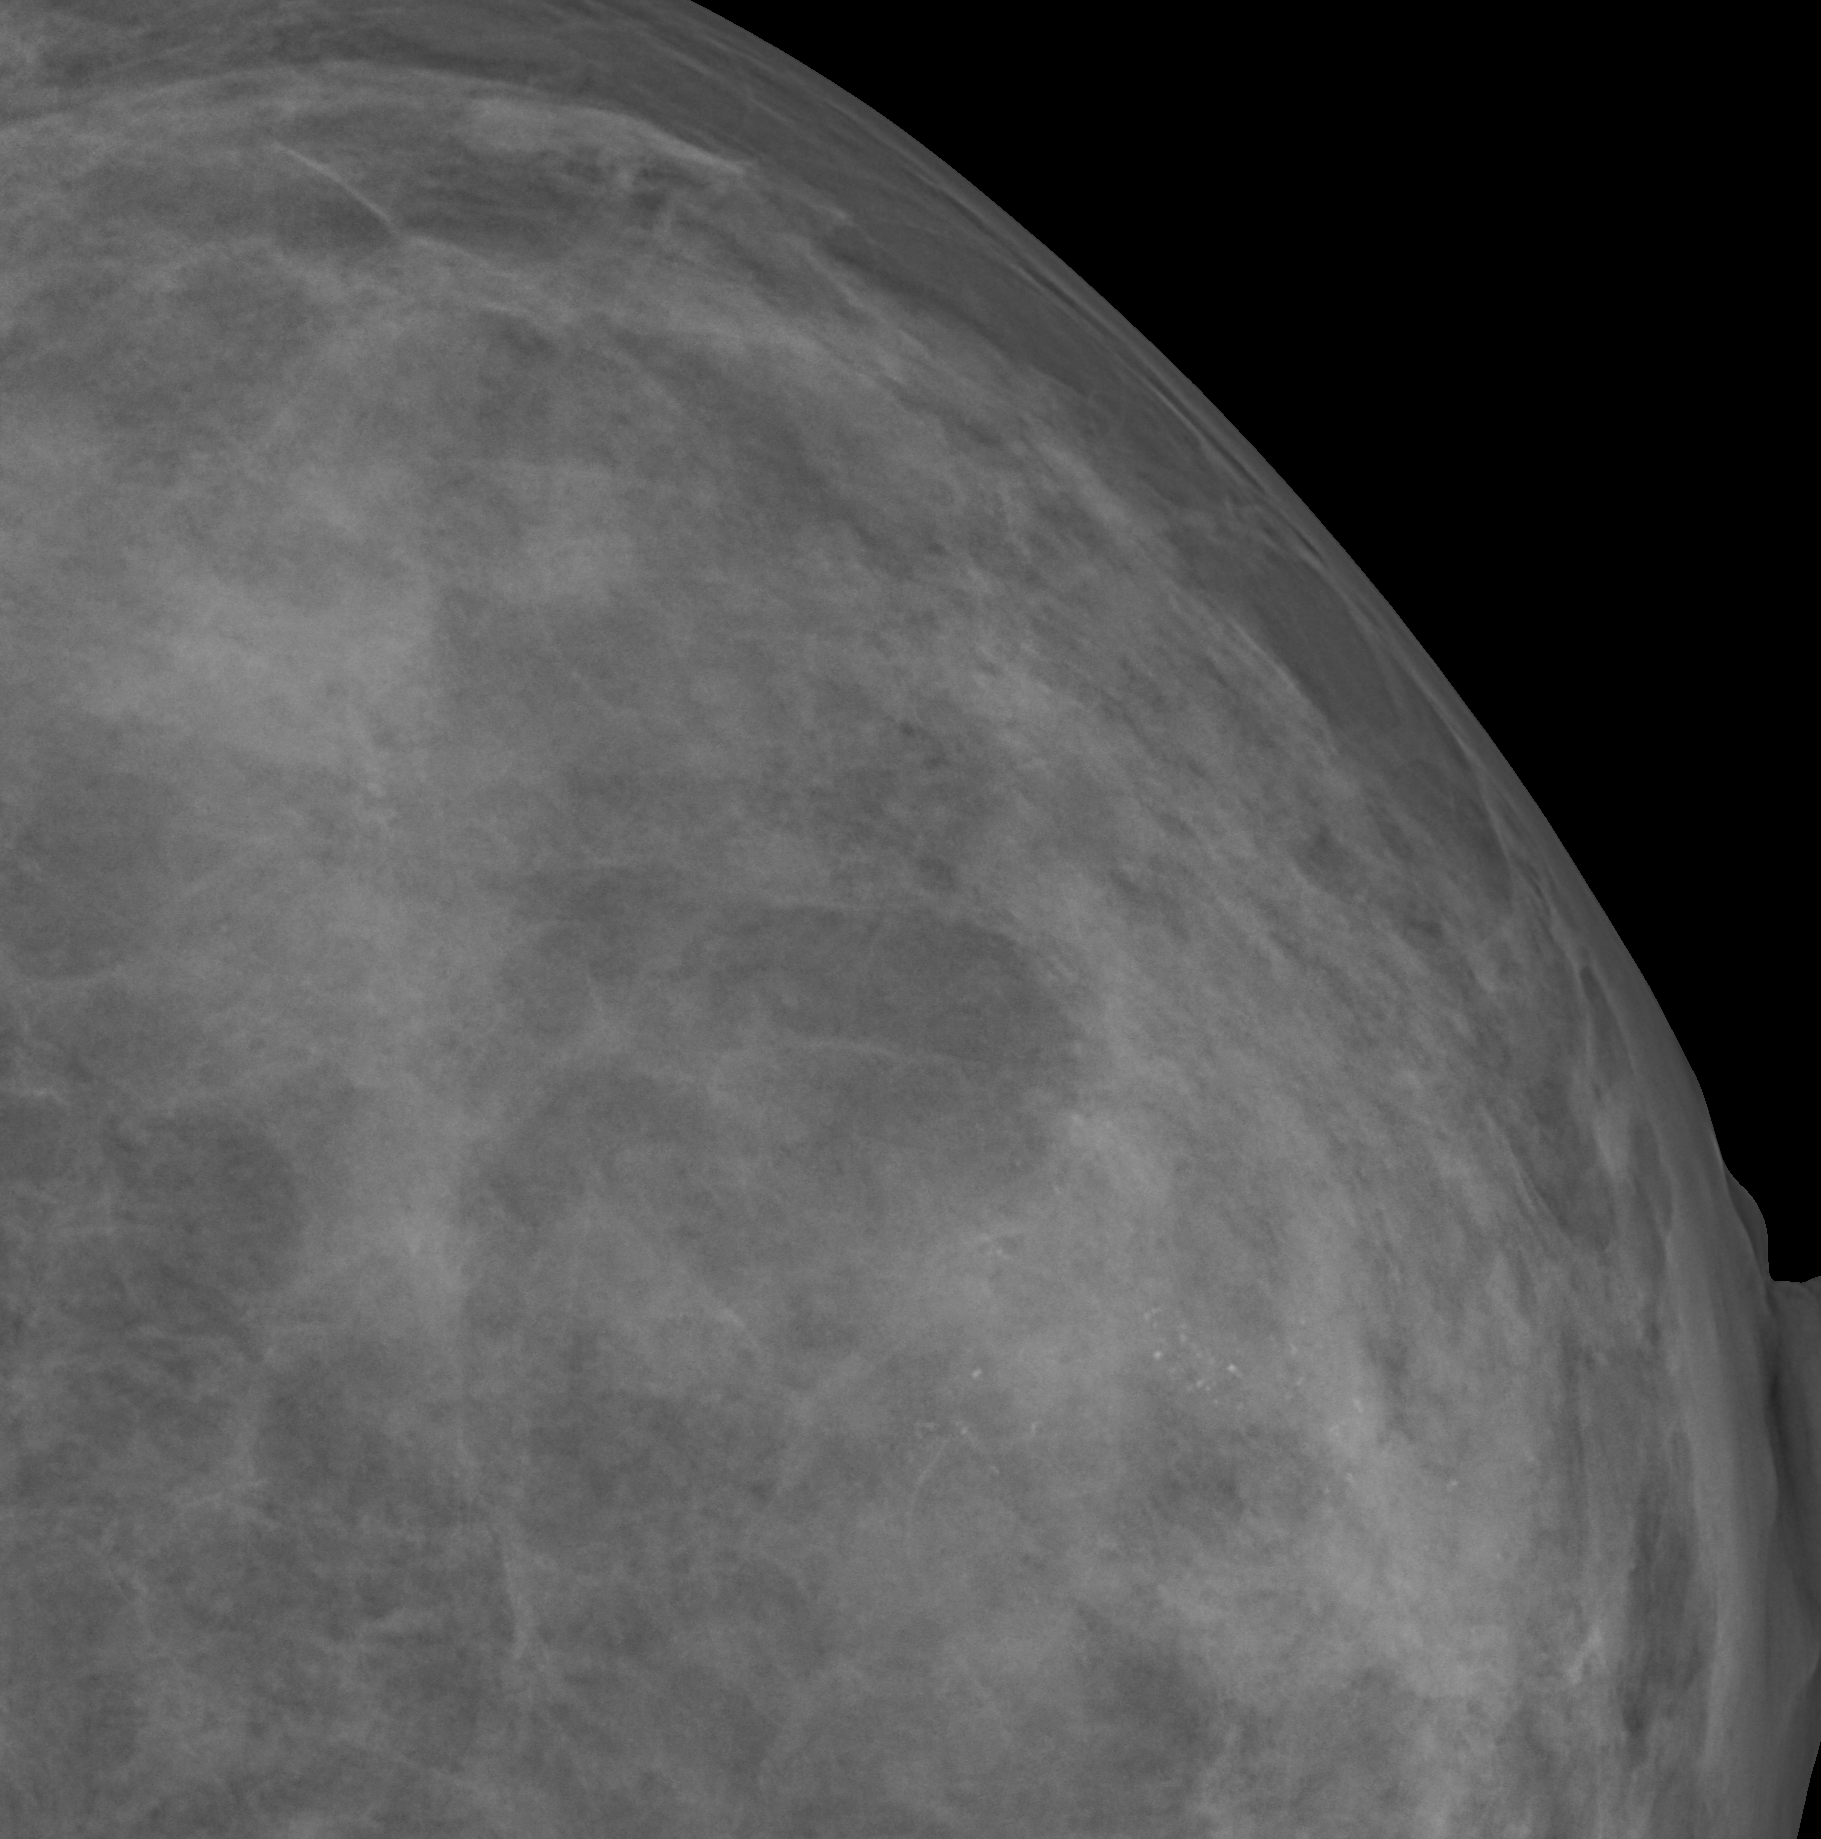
This image is cropped from a mammogram.
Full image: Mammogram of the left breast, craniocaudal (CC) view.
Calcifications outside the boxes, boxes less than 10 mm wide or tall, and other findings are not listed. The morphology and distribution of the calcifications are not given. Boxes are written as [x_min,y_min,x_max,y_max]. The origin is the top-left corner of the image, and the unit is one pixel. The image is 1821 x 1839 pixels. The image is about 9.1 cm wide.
The radiologists marked calcifications: [854,1307,1495,1520].
Size of the box: about 32 x 11 mm (width x height).